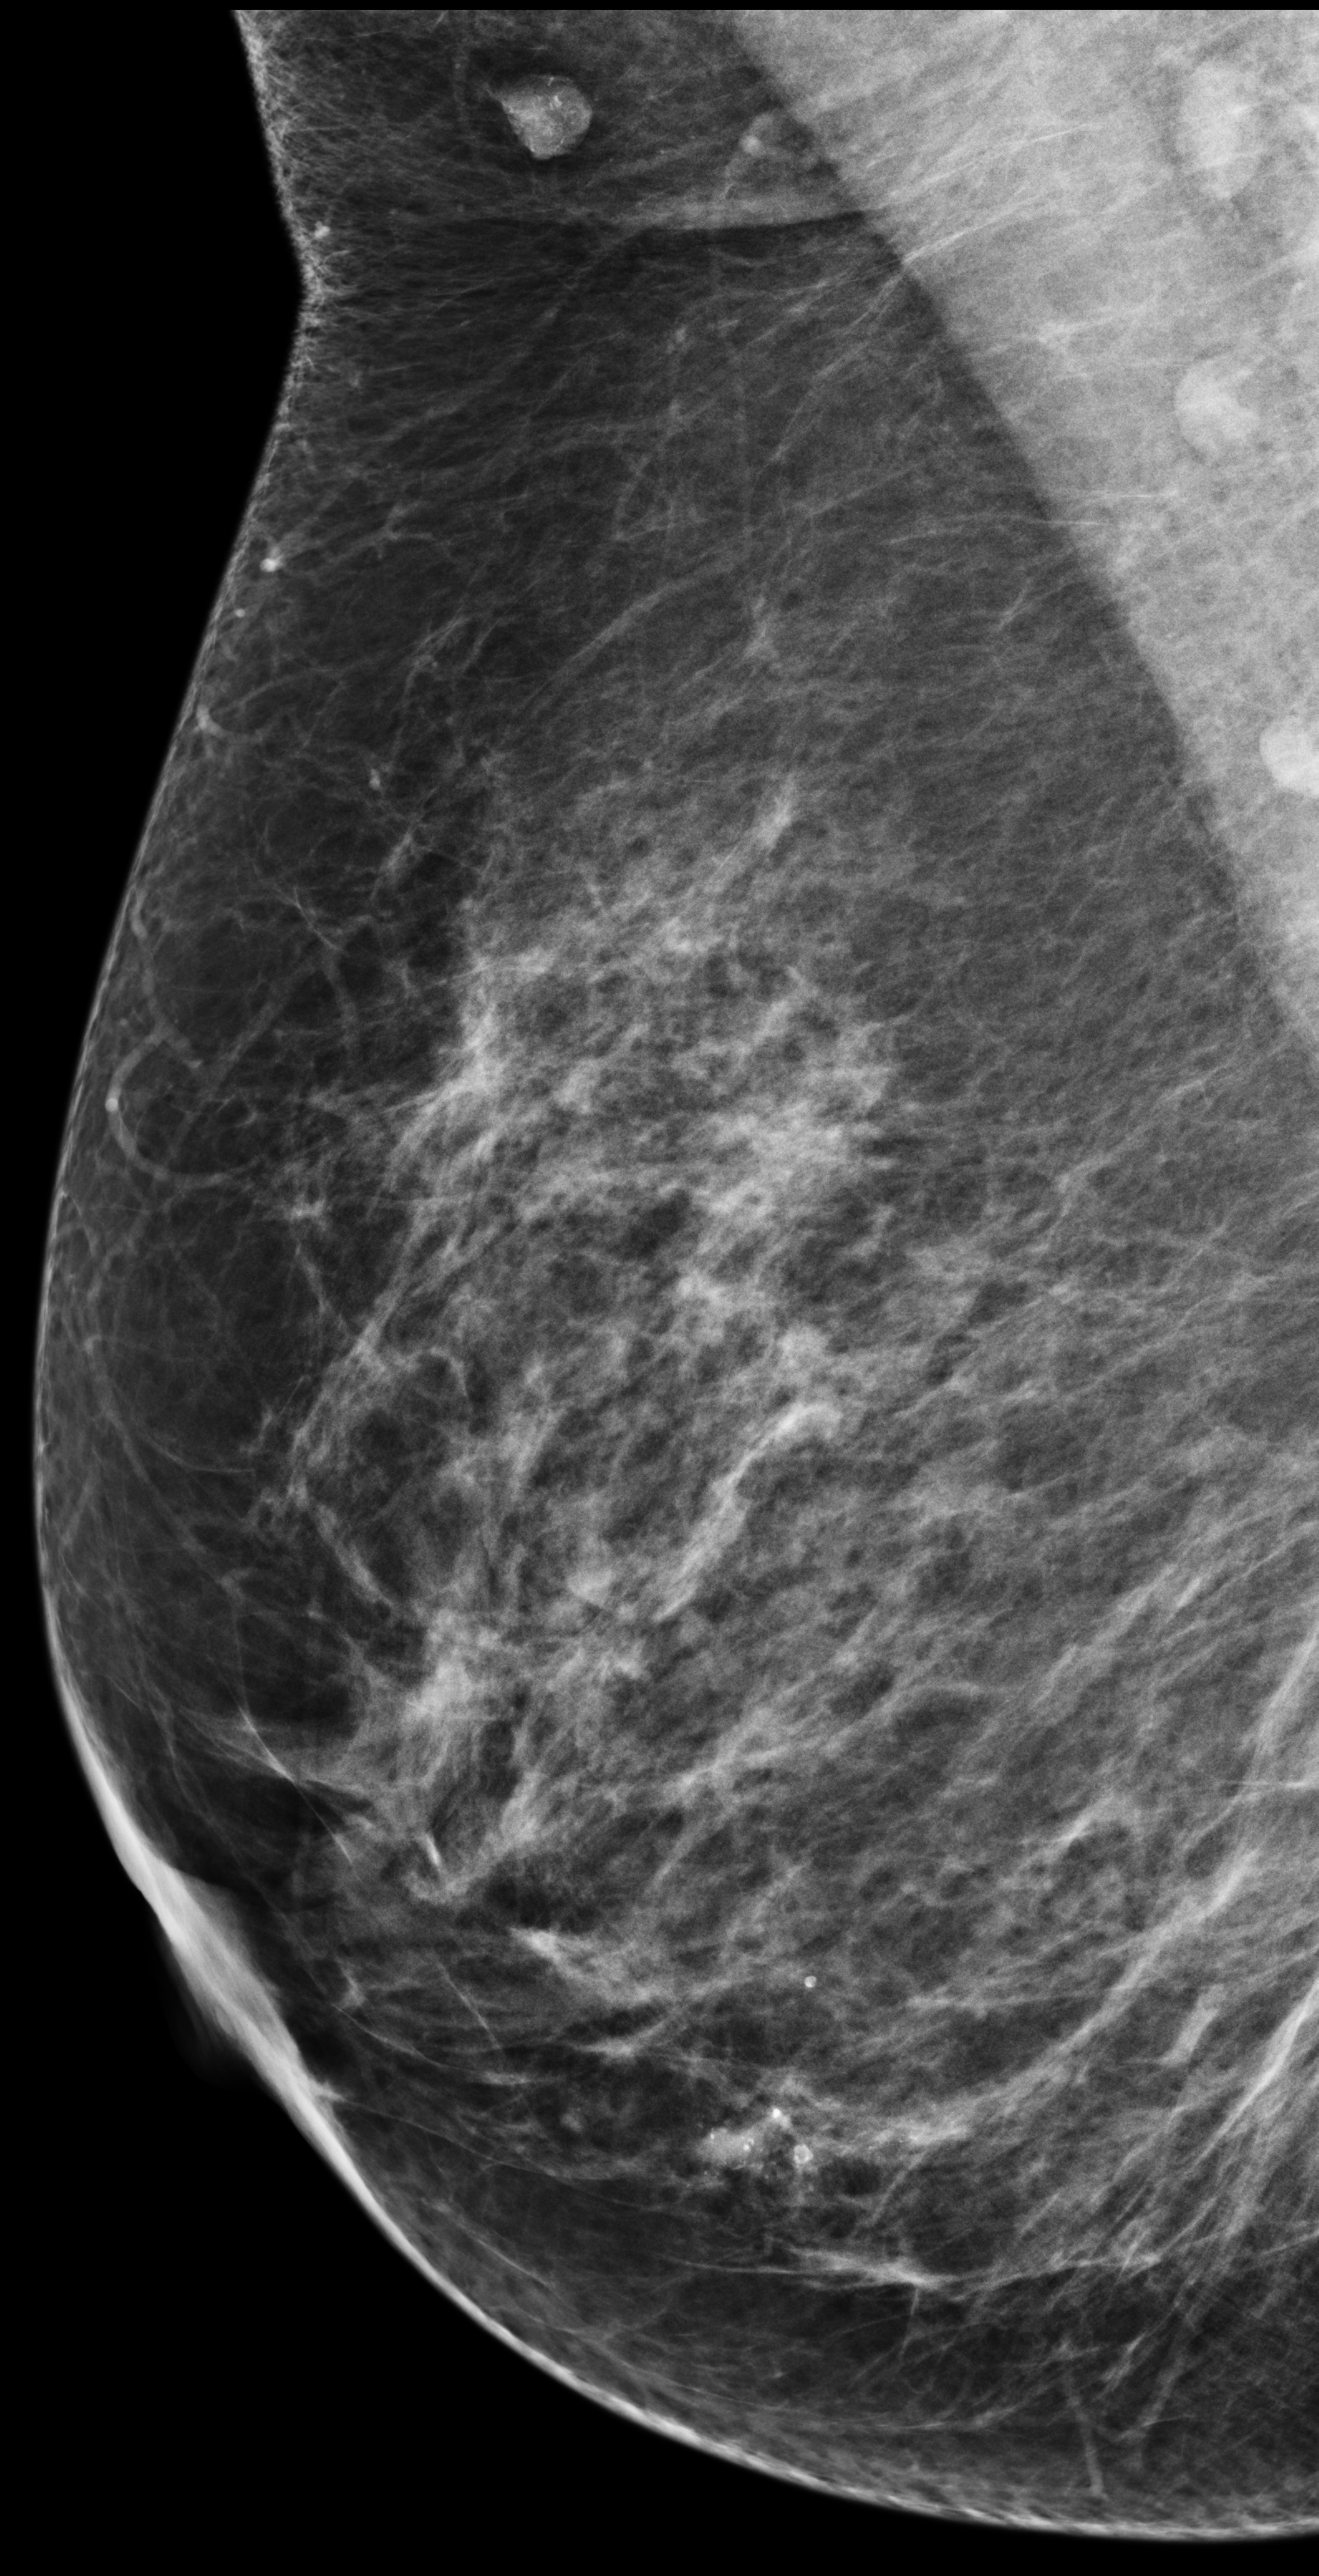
Examination: mammography. Right breast, MLO view.
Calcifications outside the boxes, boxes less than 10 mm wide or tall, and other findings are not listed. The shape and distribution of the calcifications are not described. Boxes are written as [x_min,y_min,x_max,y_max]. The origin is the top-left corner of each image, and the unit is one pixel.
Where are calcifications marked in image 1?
The radiologists marked calcifications in image 1: [681,2062,838,2201].
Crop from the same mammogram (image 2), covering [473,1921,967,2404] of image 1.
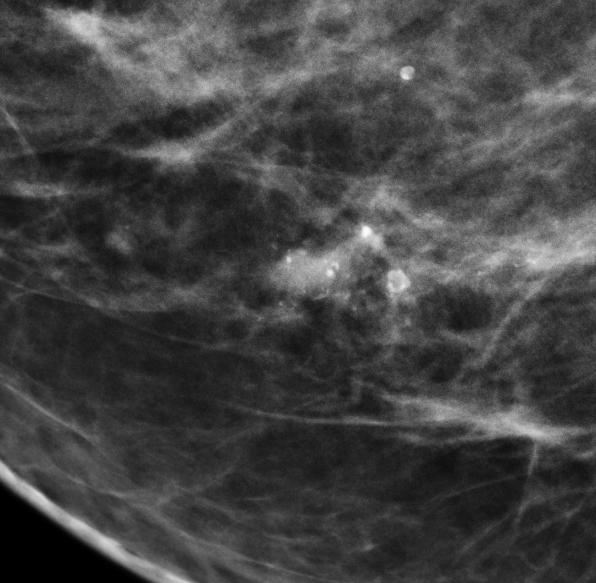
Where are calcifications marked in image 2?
In image 2, the box around the marked calcifications lies at [251,170,441,338].